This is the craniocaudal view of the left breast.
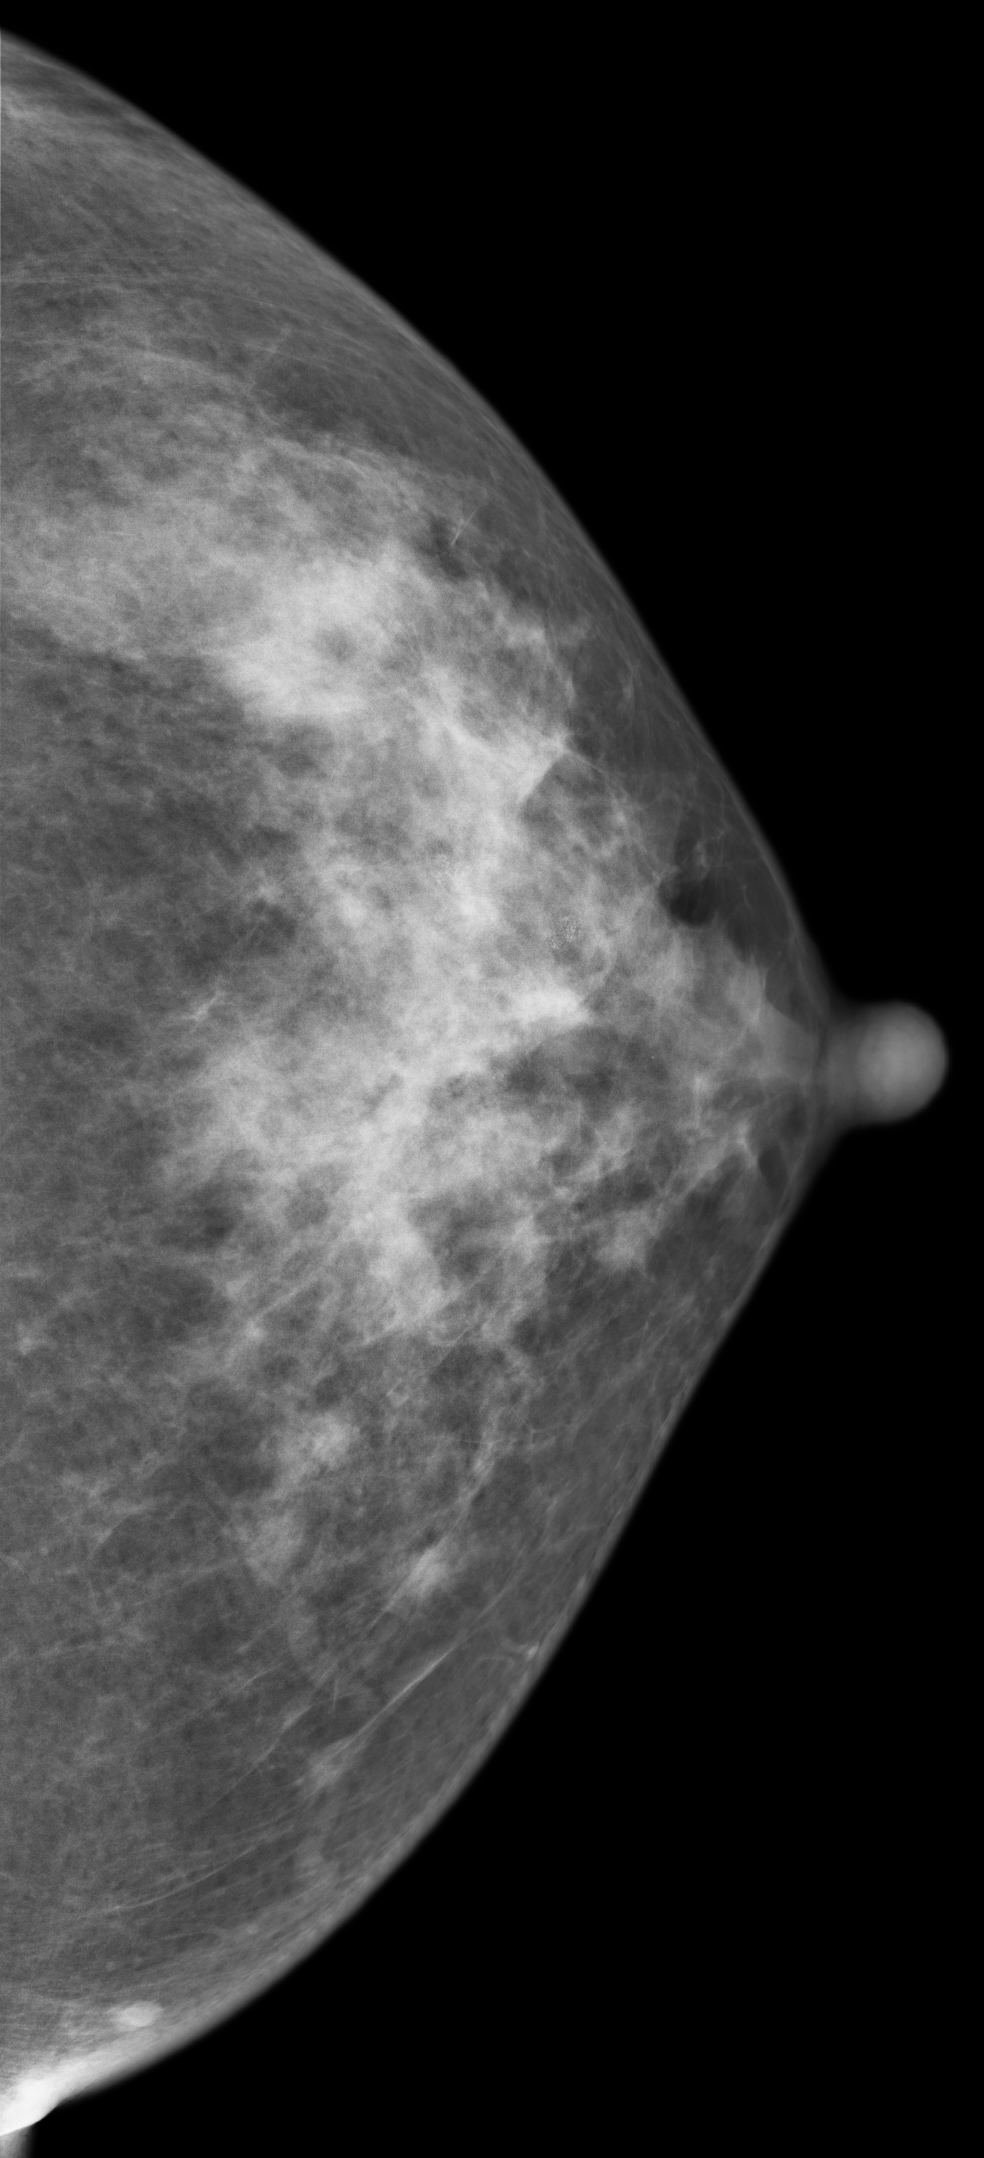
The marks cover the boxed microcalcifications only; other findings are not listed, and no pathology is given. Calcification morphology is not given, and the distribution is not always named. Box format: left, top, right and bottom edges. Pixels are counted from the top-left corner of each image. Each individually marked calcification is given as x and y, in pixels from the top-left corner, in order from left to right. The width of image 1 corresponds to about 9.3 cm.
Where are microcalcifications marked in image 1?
Marked in image 1: microcalcifications, at {"left": 414, "top": 830, "right": 599, "bottom": 954}.
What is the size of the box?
The box measures about 17 x 12 mm (width x height).
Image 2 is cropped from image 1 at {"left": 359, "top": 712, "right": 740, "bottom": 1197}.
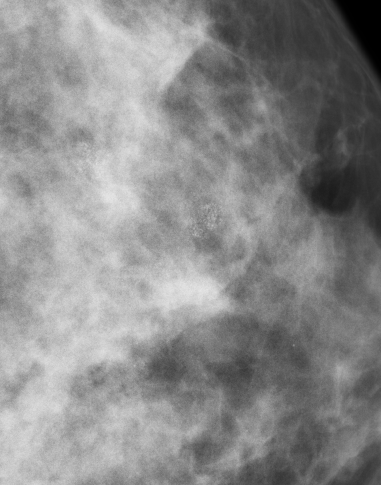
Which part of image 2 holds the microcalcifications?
Within this crop (image 2) the box around the marked calcifications lies at {"left": 55, "top": 118, "right": 240, "bottom": 242}.
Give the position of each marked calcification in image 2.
Individual microcalcifications marked in image 2 (7): {"x": 80, "y": 169}, {"x": 87, "y": 160}, {"x": 96, "y": 164}, {"x": 195, "y": 234}, {"x": 207, "y": 206}, {"x": 212, "y": 225}, {"x": 213, "y": 218}.